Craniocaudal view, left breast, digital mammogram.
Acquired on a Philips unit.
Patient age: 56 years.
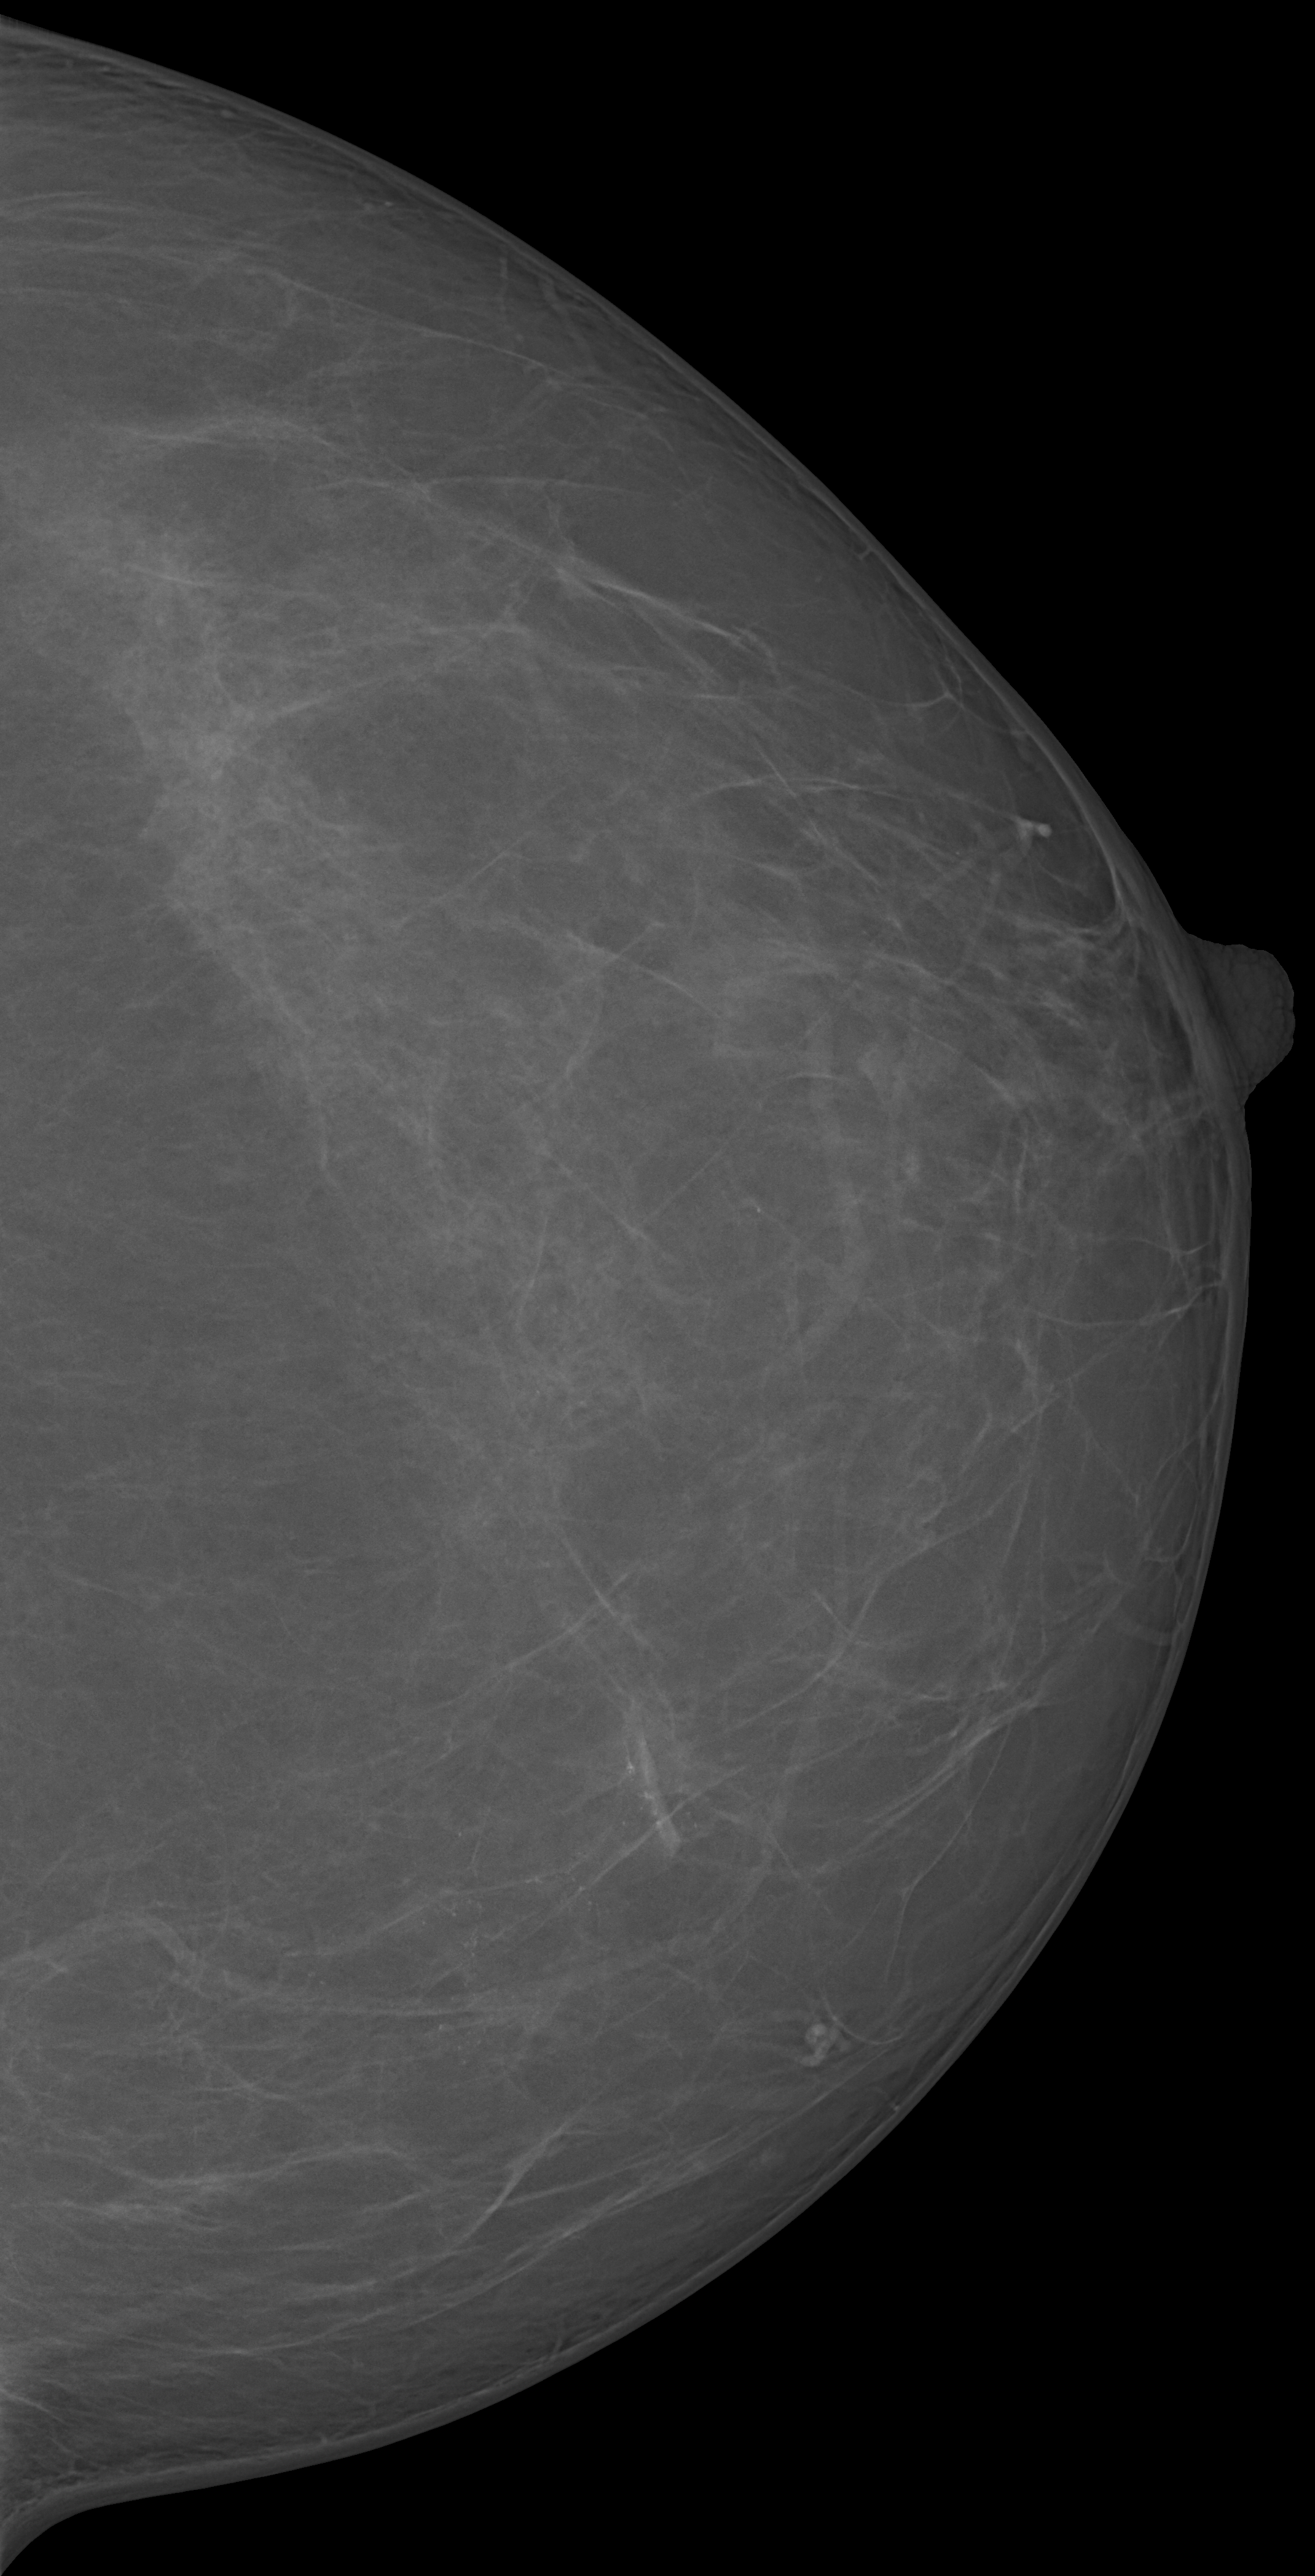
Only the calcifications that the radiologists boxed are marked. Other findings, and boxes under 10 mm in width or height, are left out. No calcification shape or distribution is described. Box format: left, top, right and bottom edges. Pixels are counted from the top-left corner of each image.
Marked calcifications in image 1: (left=272, top=1705, right=746, bottom=2086)
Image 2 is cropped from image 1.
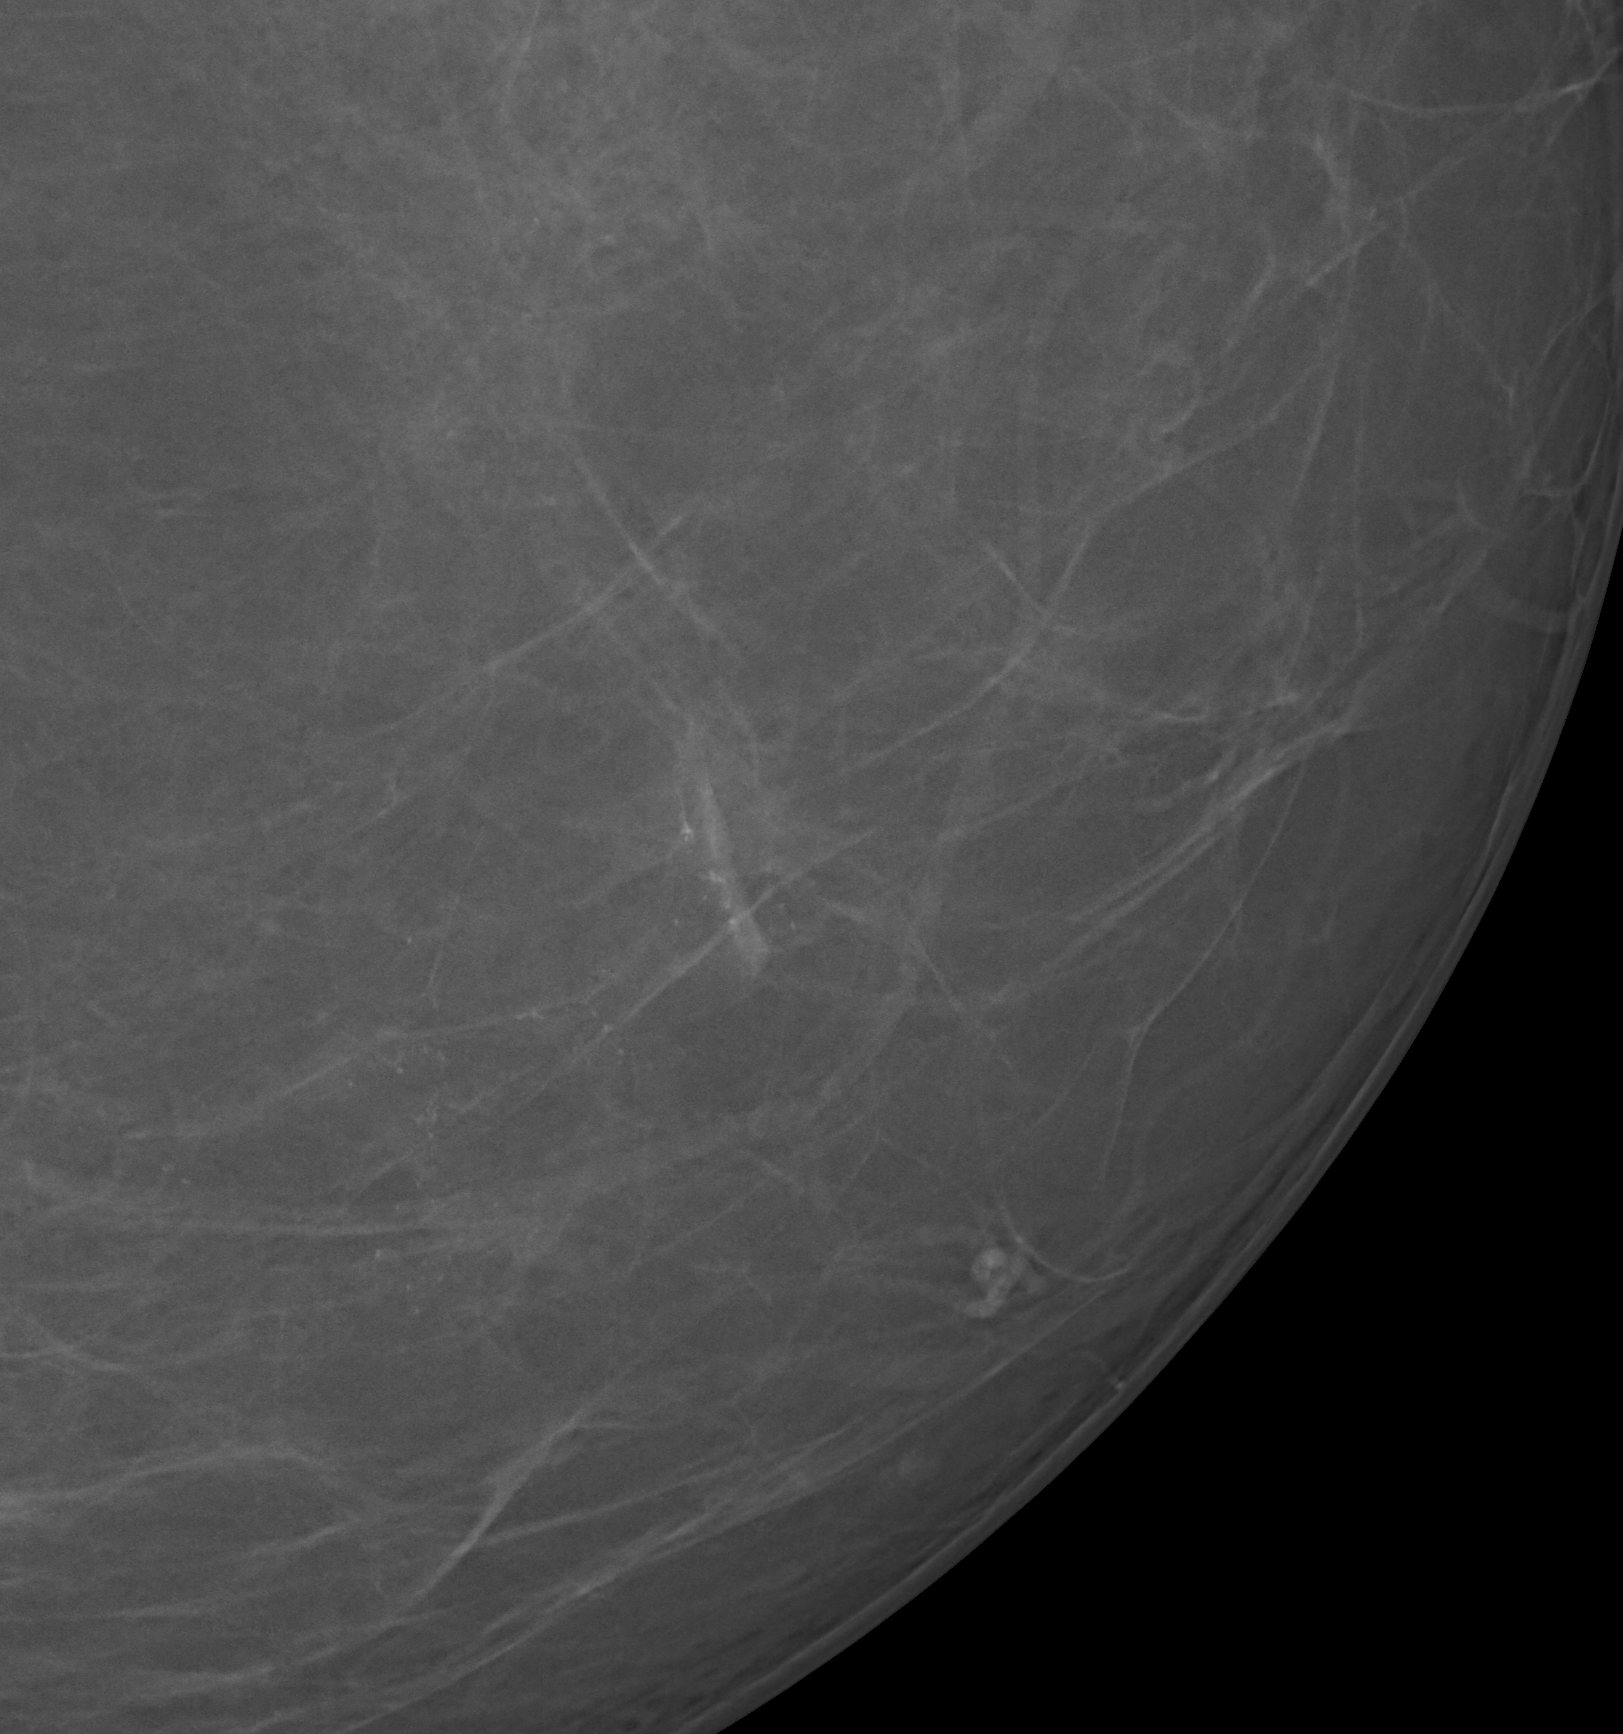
Marked calcifications in image 2: (left=103, top=730, right=875, bottom=1349)